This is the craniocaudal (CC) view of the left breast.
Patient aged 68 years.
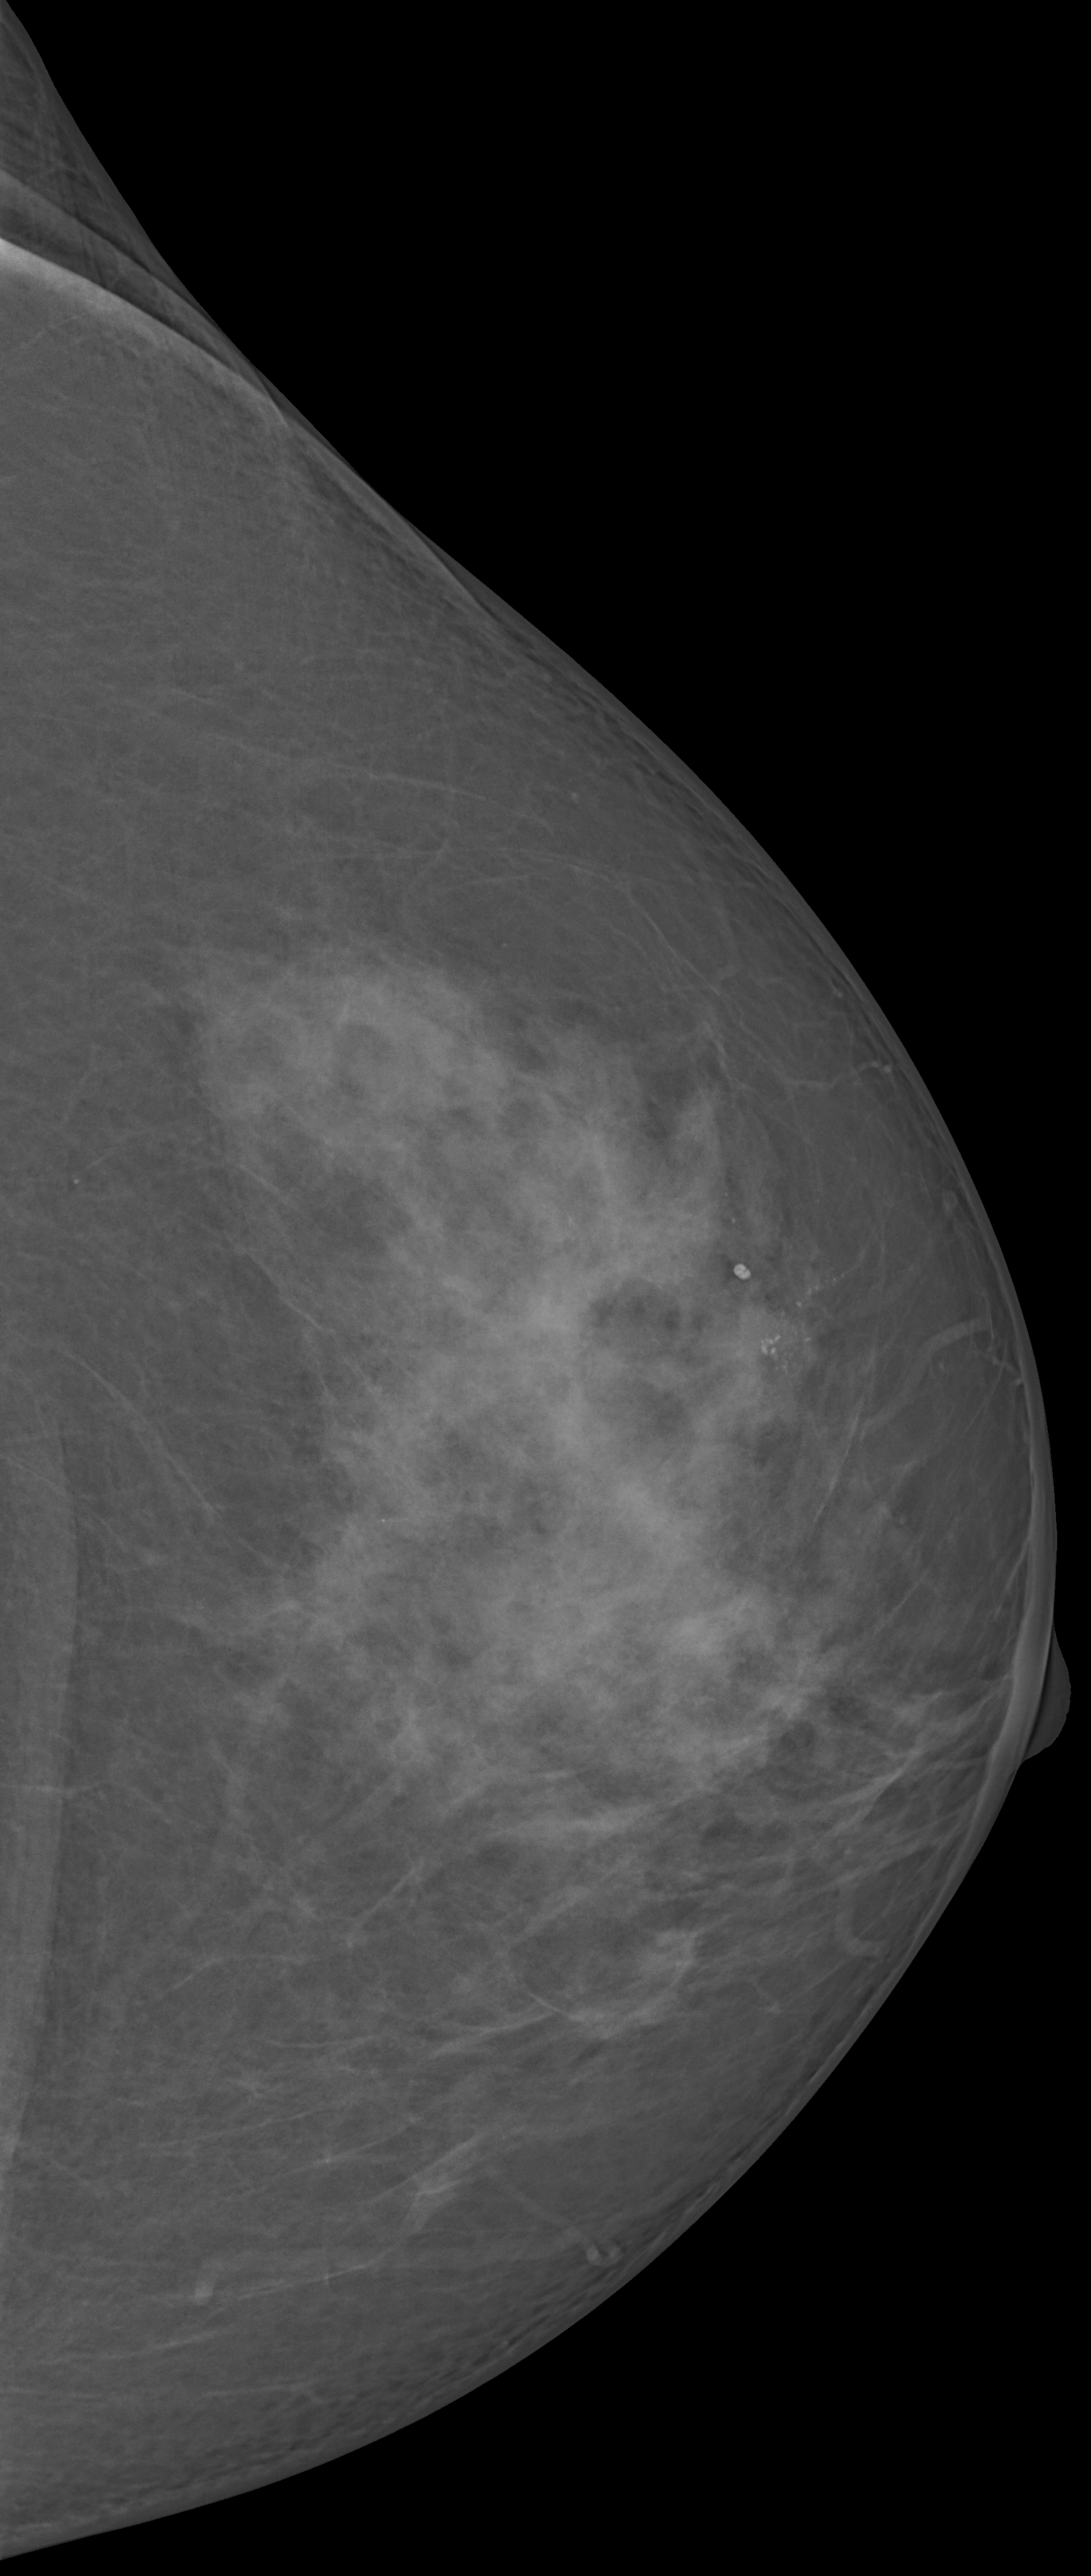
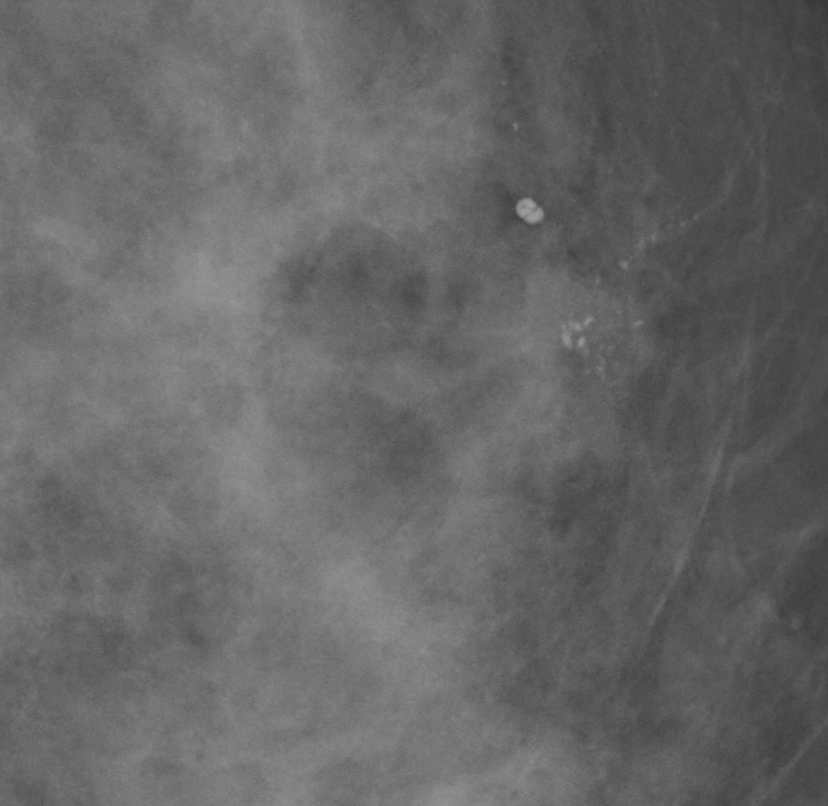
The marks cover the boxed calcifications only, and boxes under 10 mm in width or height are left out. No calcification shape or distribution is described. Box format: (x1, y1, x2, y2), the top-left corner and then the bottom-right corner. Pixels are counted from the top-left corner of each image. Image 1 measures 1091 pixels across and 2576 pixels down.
Marked in image 1: calcifications, at (739, 1258, 860, 1382).
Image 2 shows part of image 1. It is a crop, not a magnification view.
Marked in image 2: calcifications, at (524, 189, 726, 393).